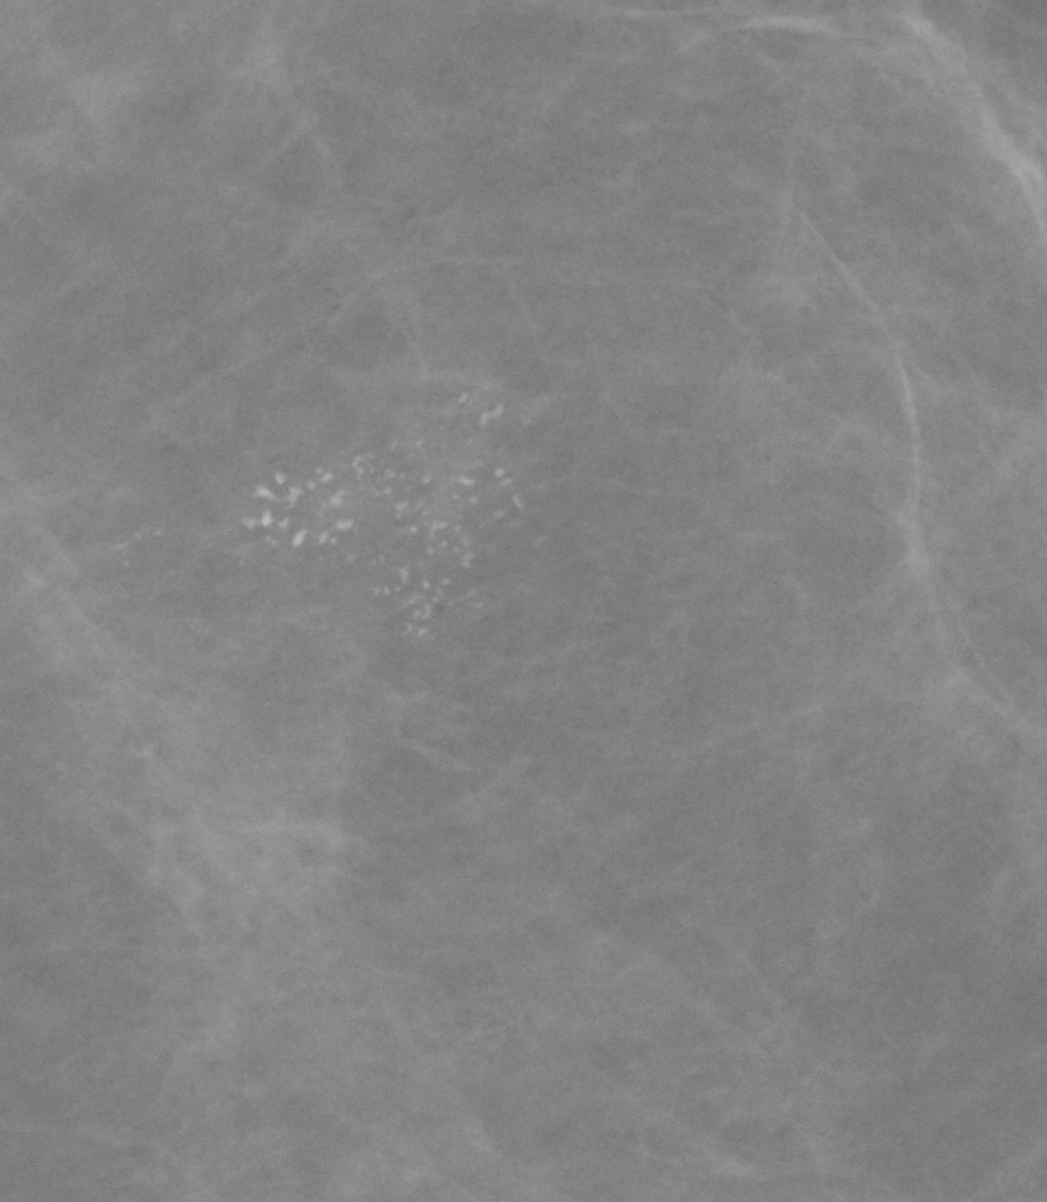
Cropped detail of a digital mammogram.
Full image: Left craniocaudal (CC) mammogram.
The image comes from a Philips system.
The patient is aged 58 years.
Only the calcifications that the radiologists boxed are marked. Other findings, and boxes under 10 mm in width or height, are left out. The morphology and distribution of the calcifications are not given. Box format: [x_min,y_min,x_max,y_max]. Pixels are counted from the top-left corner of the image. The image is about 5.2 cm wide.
Marked calcifications: [172,379,571,675]
Box size (width x height): about 20 x 15 mm